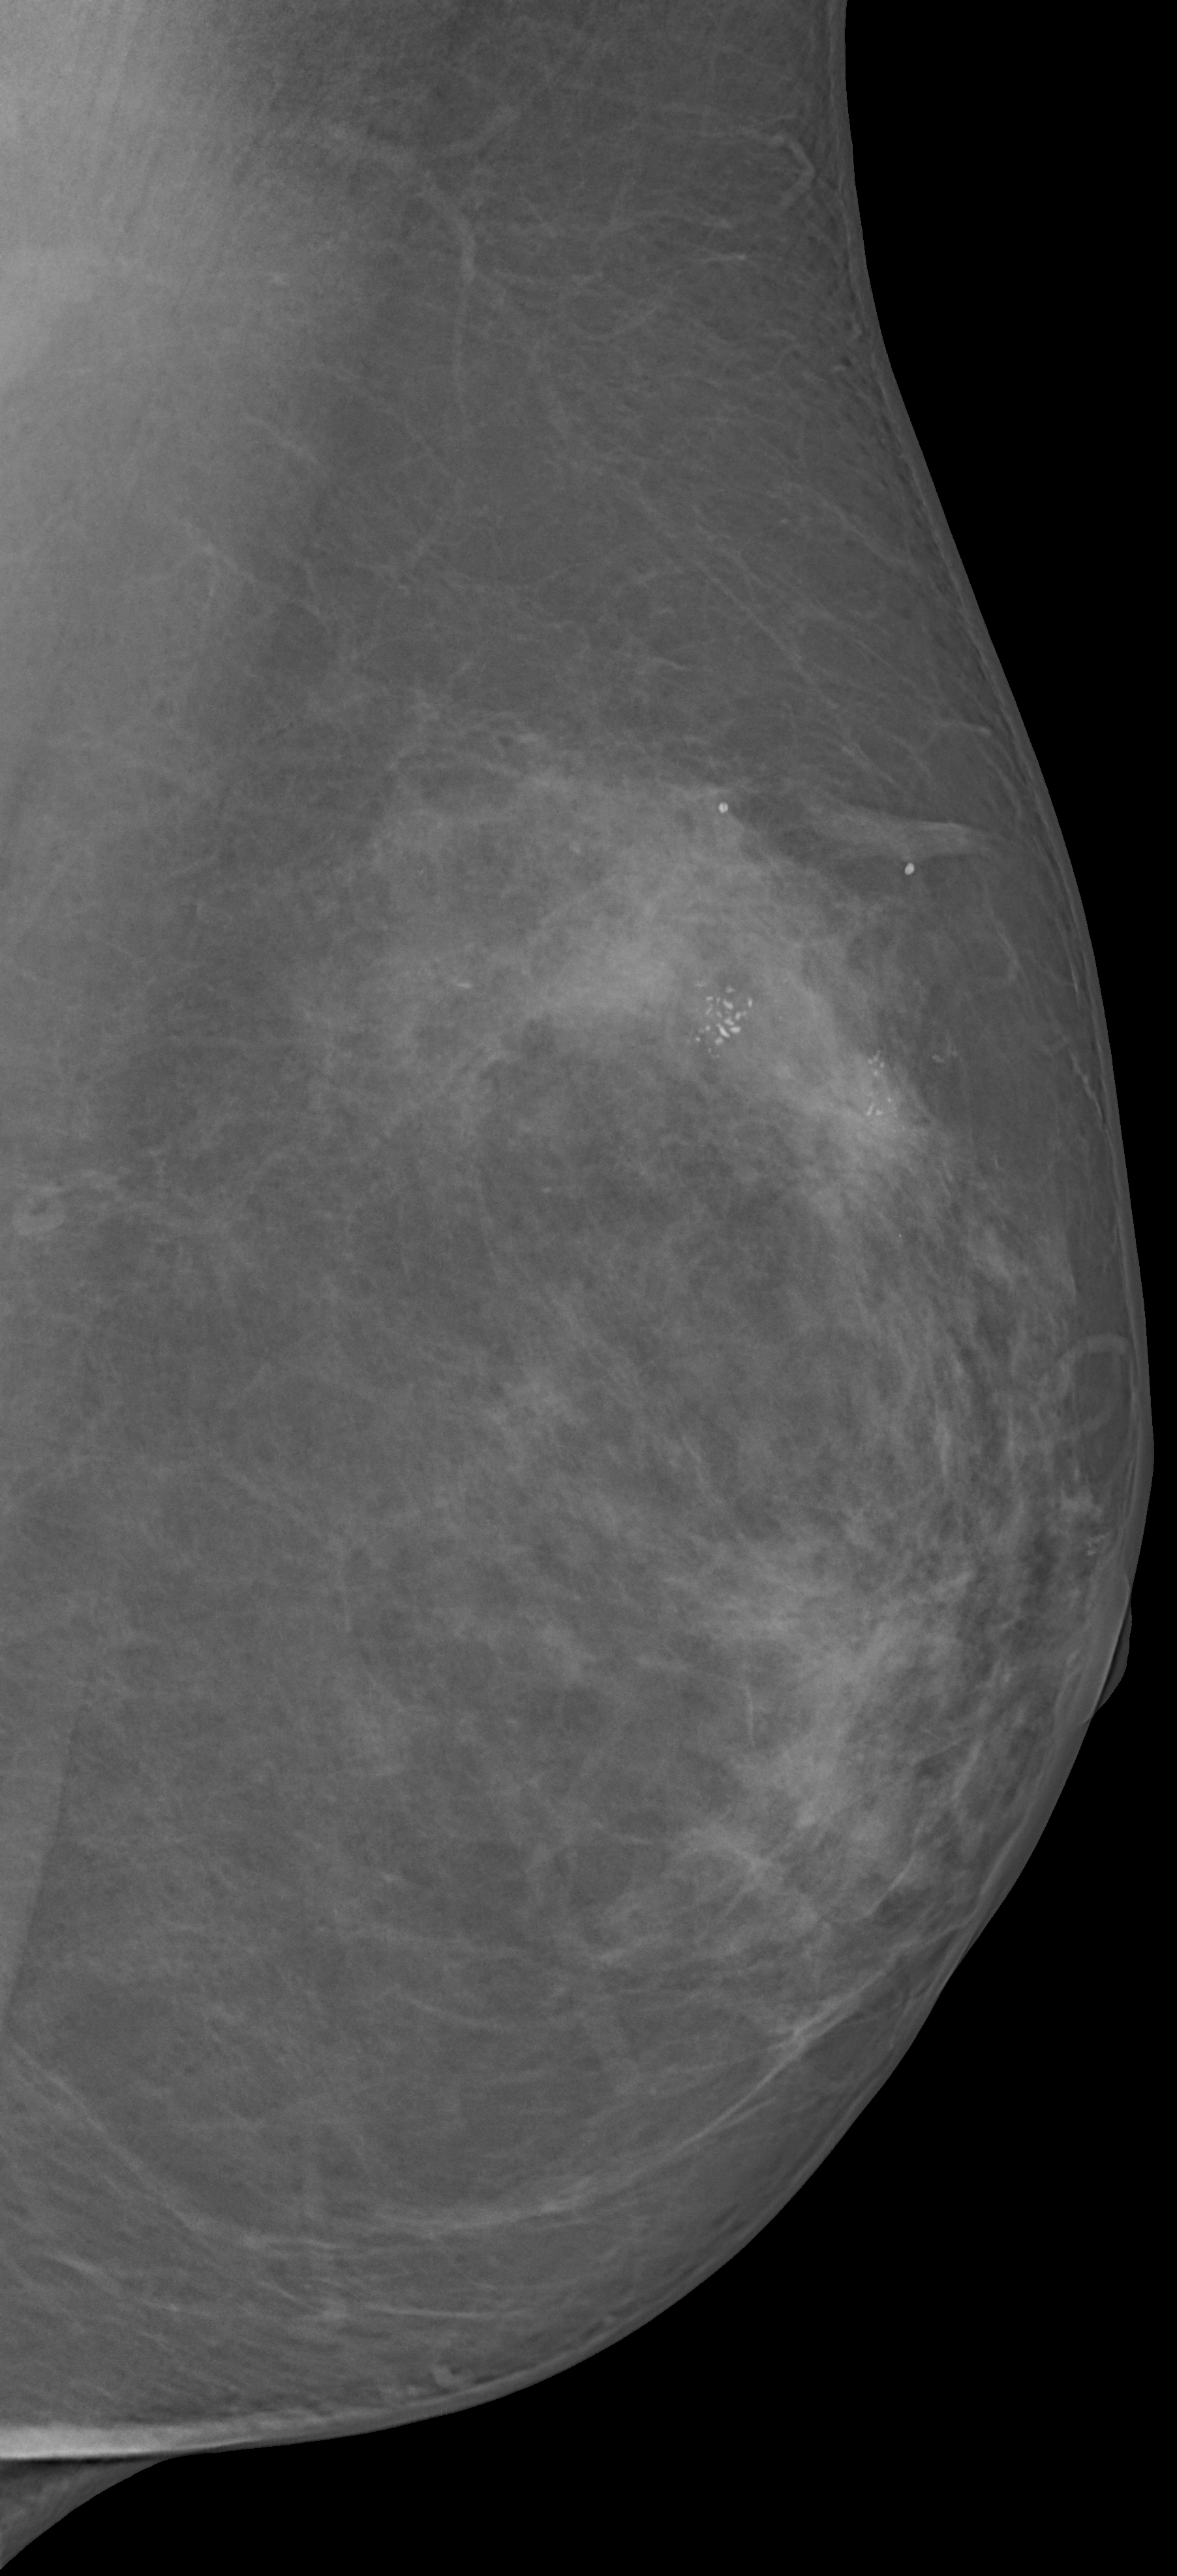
MLO view, left breast, digital mammogram.
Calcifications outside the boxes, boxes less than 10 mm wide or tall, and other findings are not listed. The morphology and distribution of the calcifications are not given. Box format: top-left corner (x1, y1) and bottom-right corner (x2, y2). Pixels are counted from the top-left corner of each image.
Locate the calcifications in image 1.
Calcifications are marked in image 1 (one box): {"x1": 692, "y1": 965, "x2": 928, "y2": 1154}.
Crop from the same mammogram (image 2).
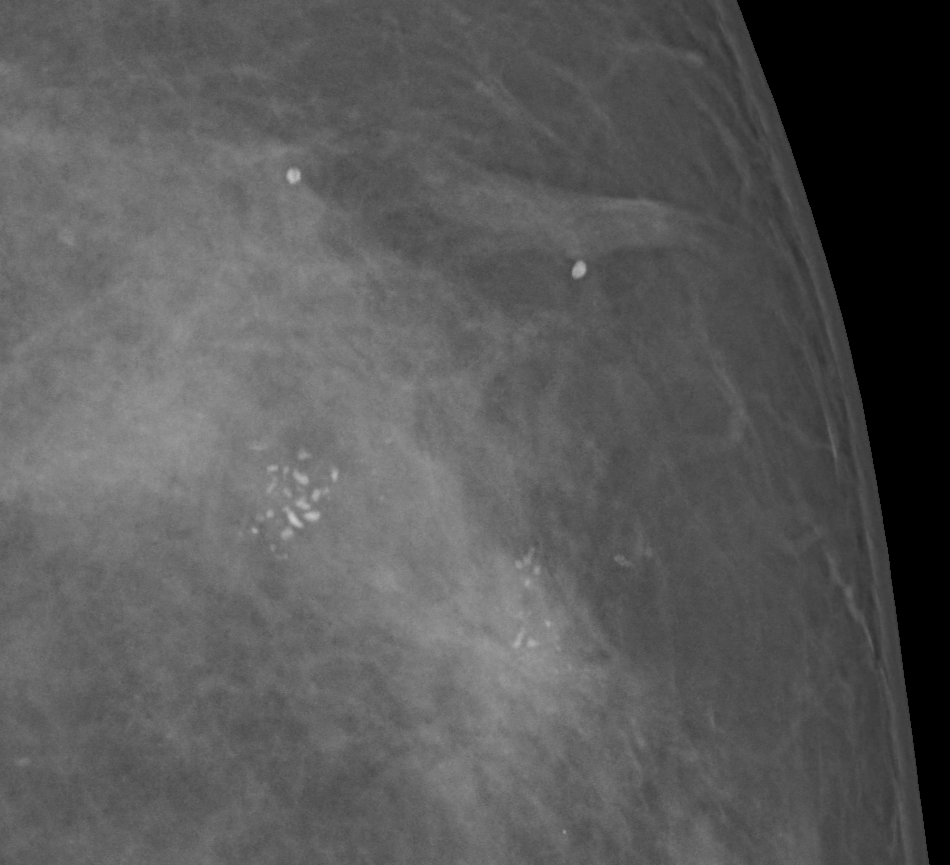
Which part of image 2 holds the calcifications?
The marked calcifications lie within {"x1": 246, "y1": 417, "x2": 608, "y2": 707} in image 2.